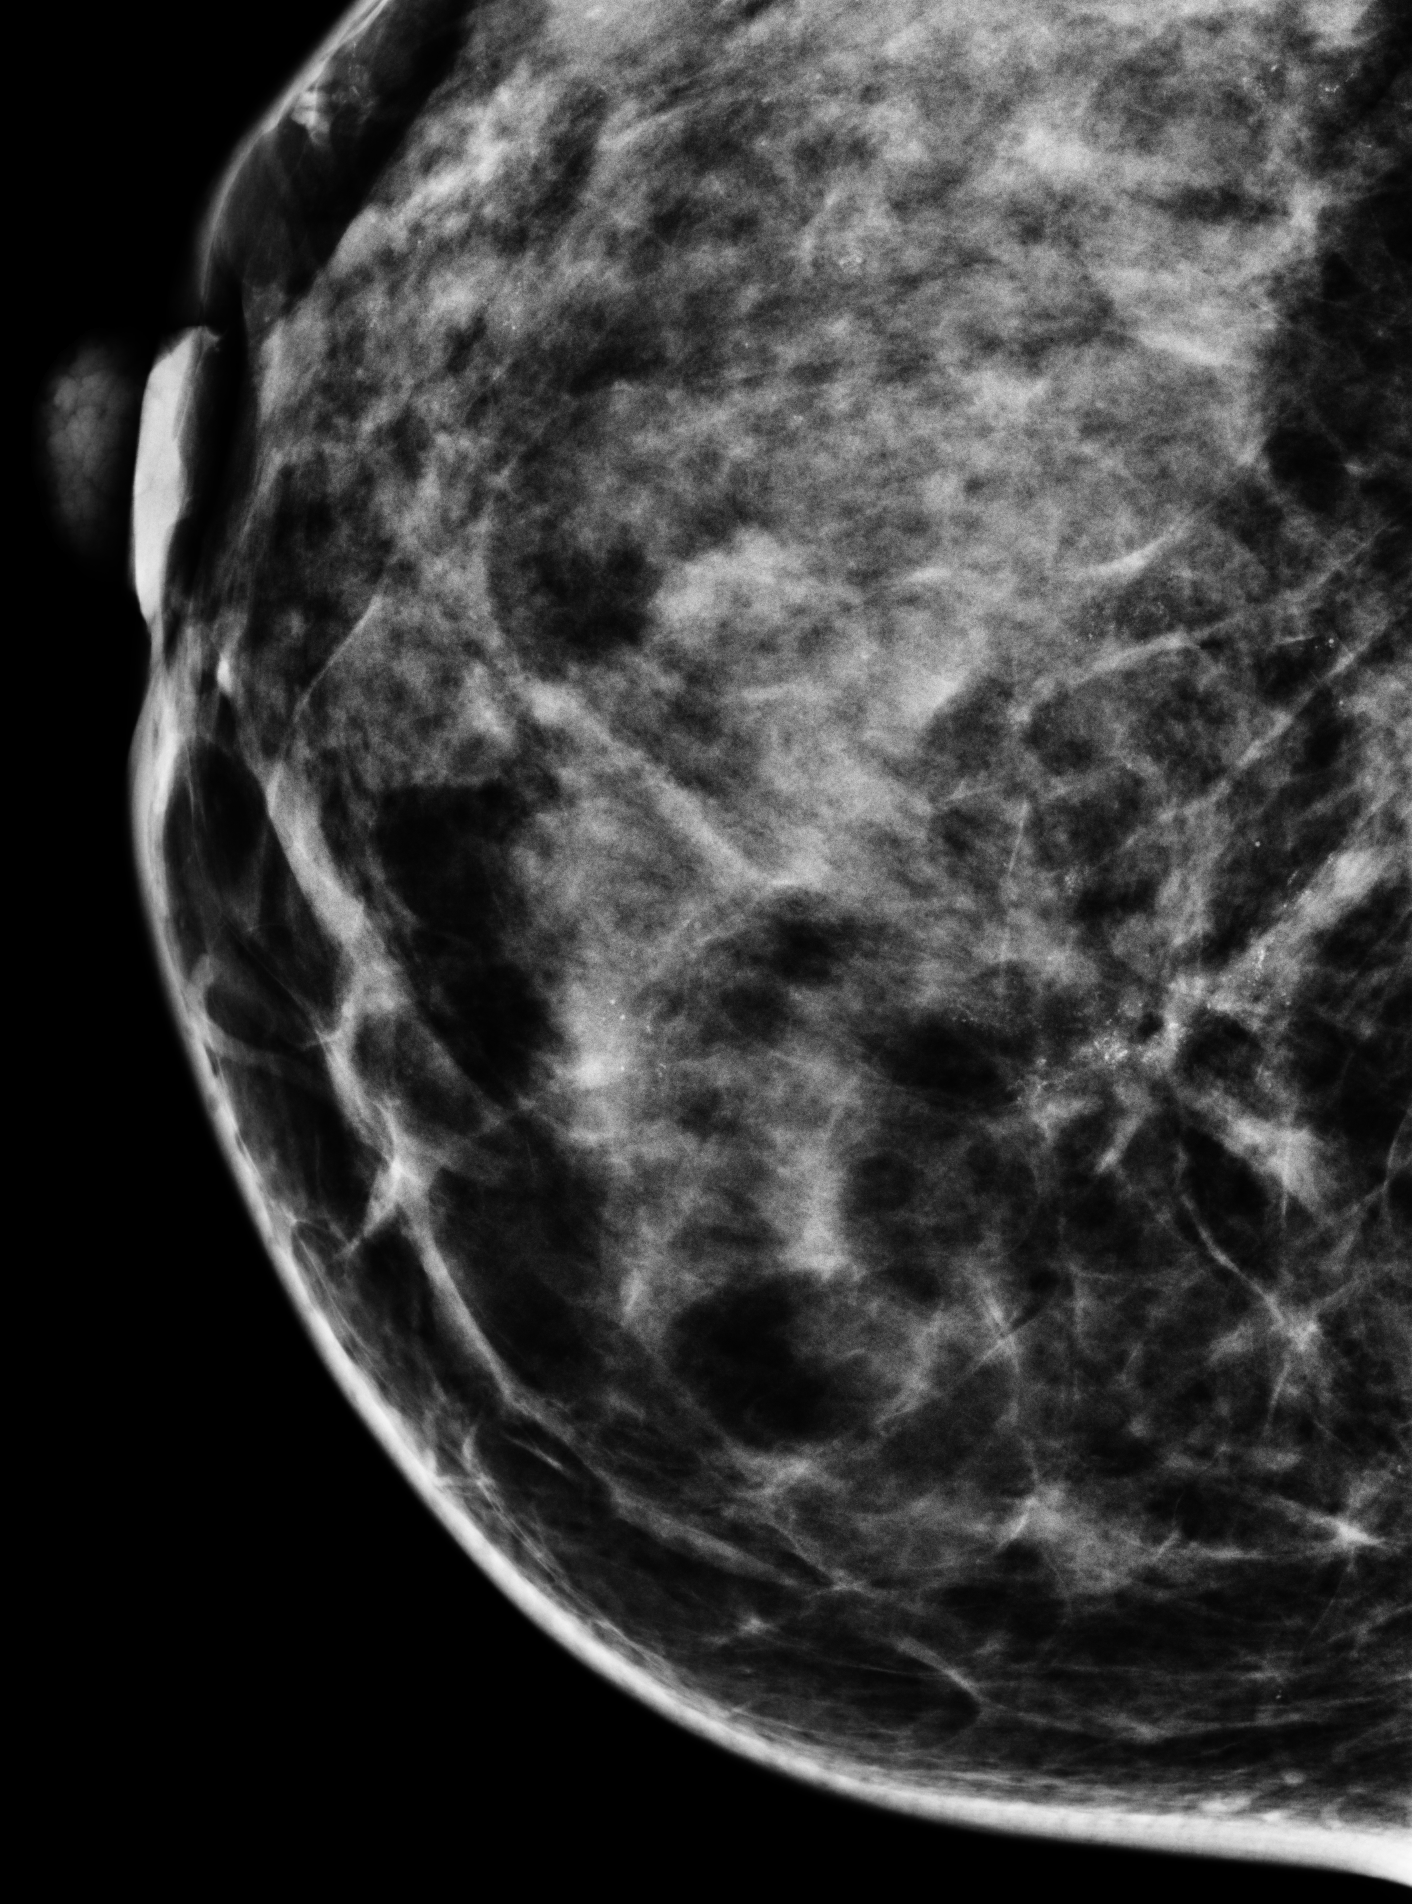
Cropped detail of a digital mammogram.
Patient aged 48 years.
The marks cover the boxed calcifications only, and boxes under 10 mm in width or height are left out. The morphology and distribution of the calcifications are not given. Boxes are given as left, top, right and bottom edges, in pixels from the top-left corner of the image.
Marked: calcifications, at (left=514, top=805, right=1379, bottom=1233).